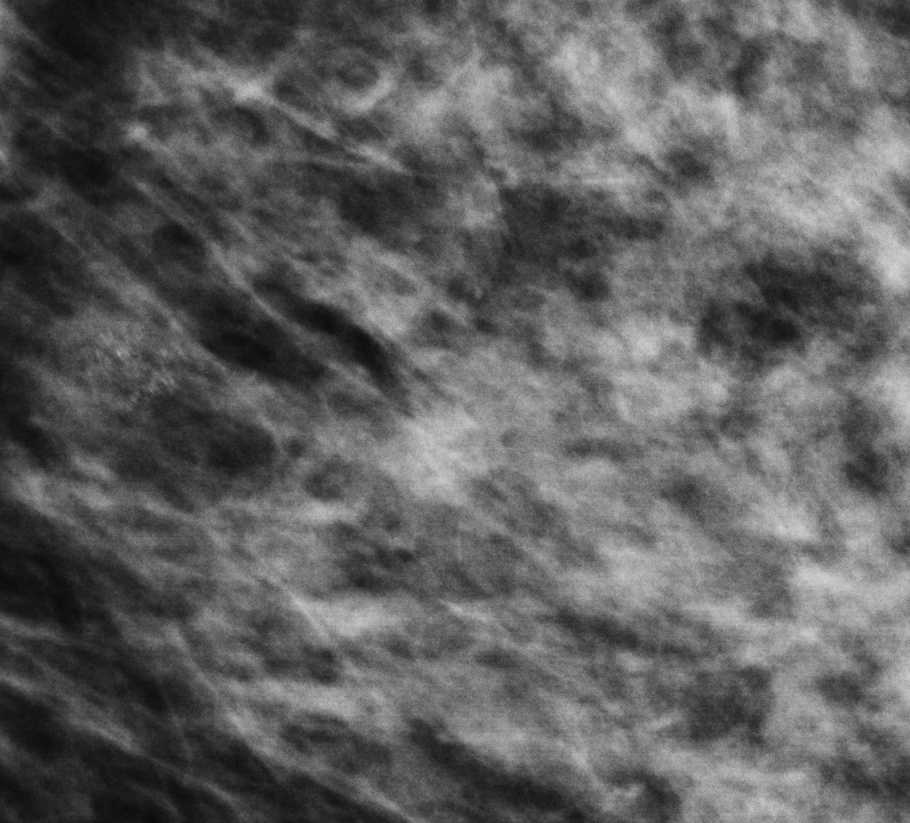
This image is cropped from a mammogram.
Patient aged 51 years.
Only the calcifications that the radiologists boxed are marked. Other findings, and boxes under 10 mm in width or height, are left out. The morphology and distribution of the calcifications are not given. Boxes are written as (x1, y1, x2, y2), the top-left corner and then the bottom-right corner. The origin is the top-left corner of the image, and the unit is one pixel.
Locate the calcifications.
The radiologists marked microcalcifications: (31, 285, 217, 456).